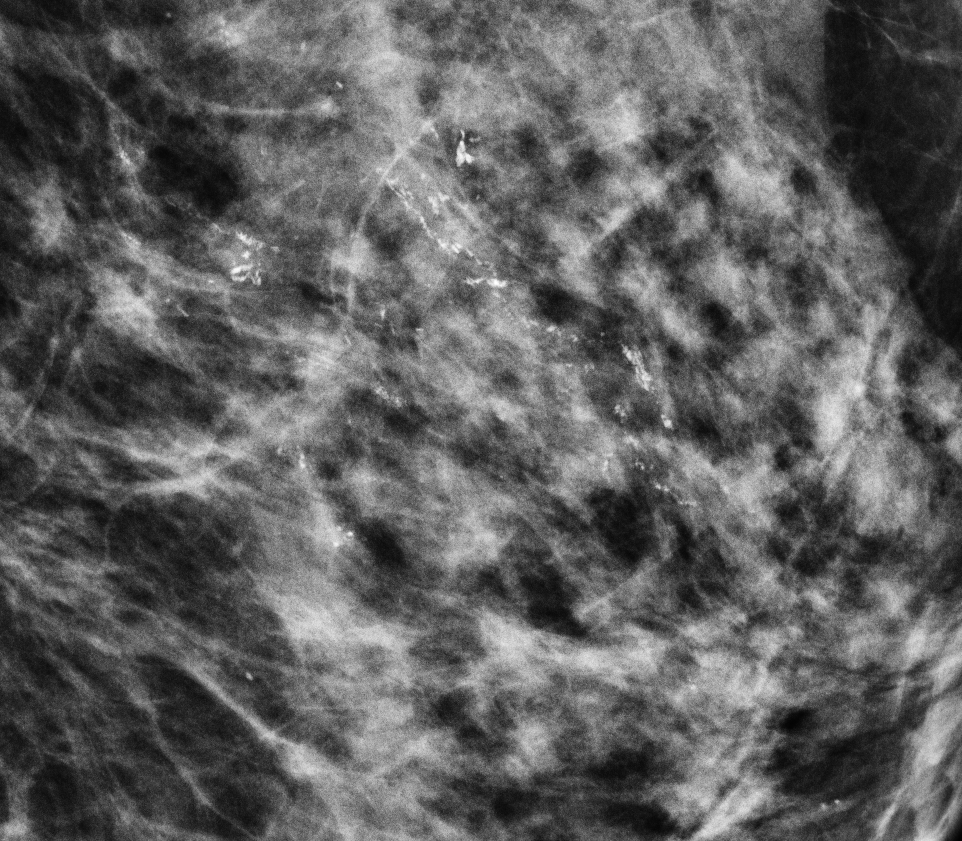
This image is cropped from a mammogram.
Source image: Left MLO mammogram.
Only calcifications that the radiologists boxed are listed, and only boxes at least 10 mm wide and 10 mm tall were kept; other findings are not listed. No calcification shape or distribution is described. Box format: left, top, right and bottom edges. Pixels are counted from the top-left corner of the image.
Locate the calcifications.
Marked: calcifications, at {"left": 533, "top": 316, "right": 747, "bottom": 511}.